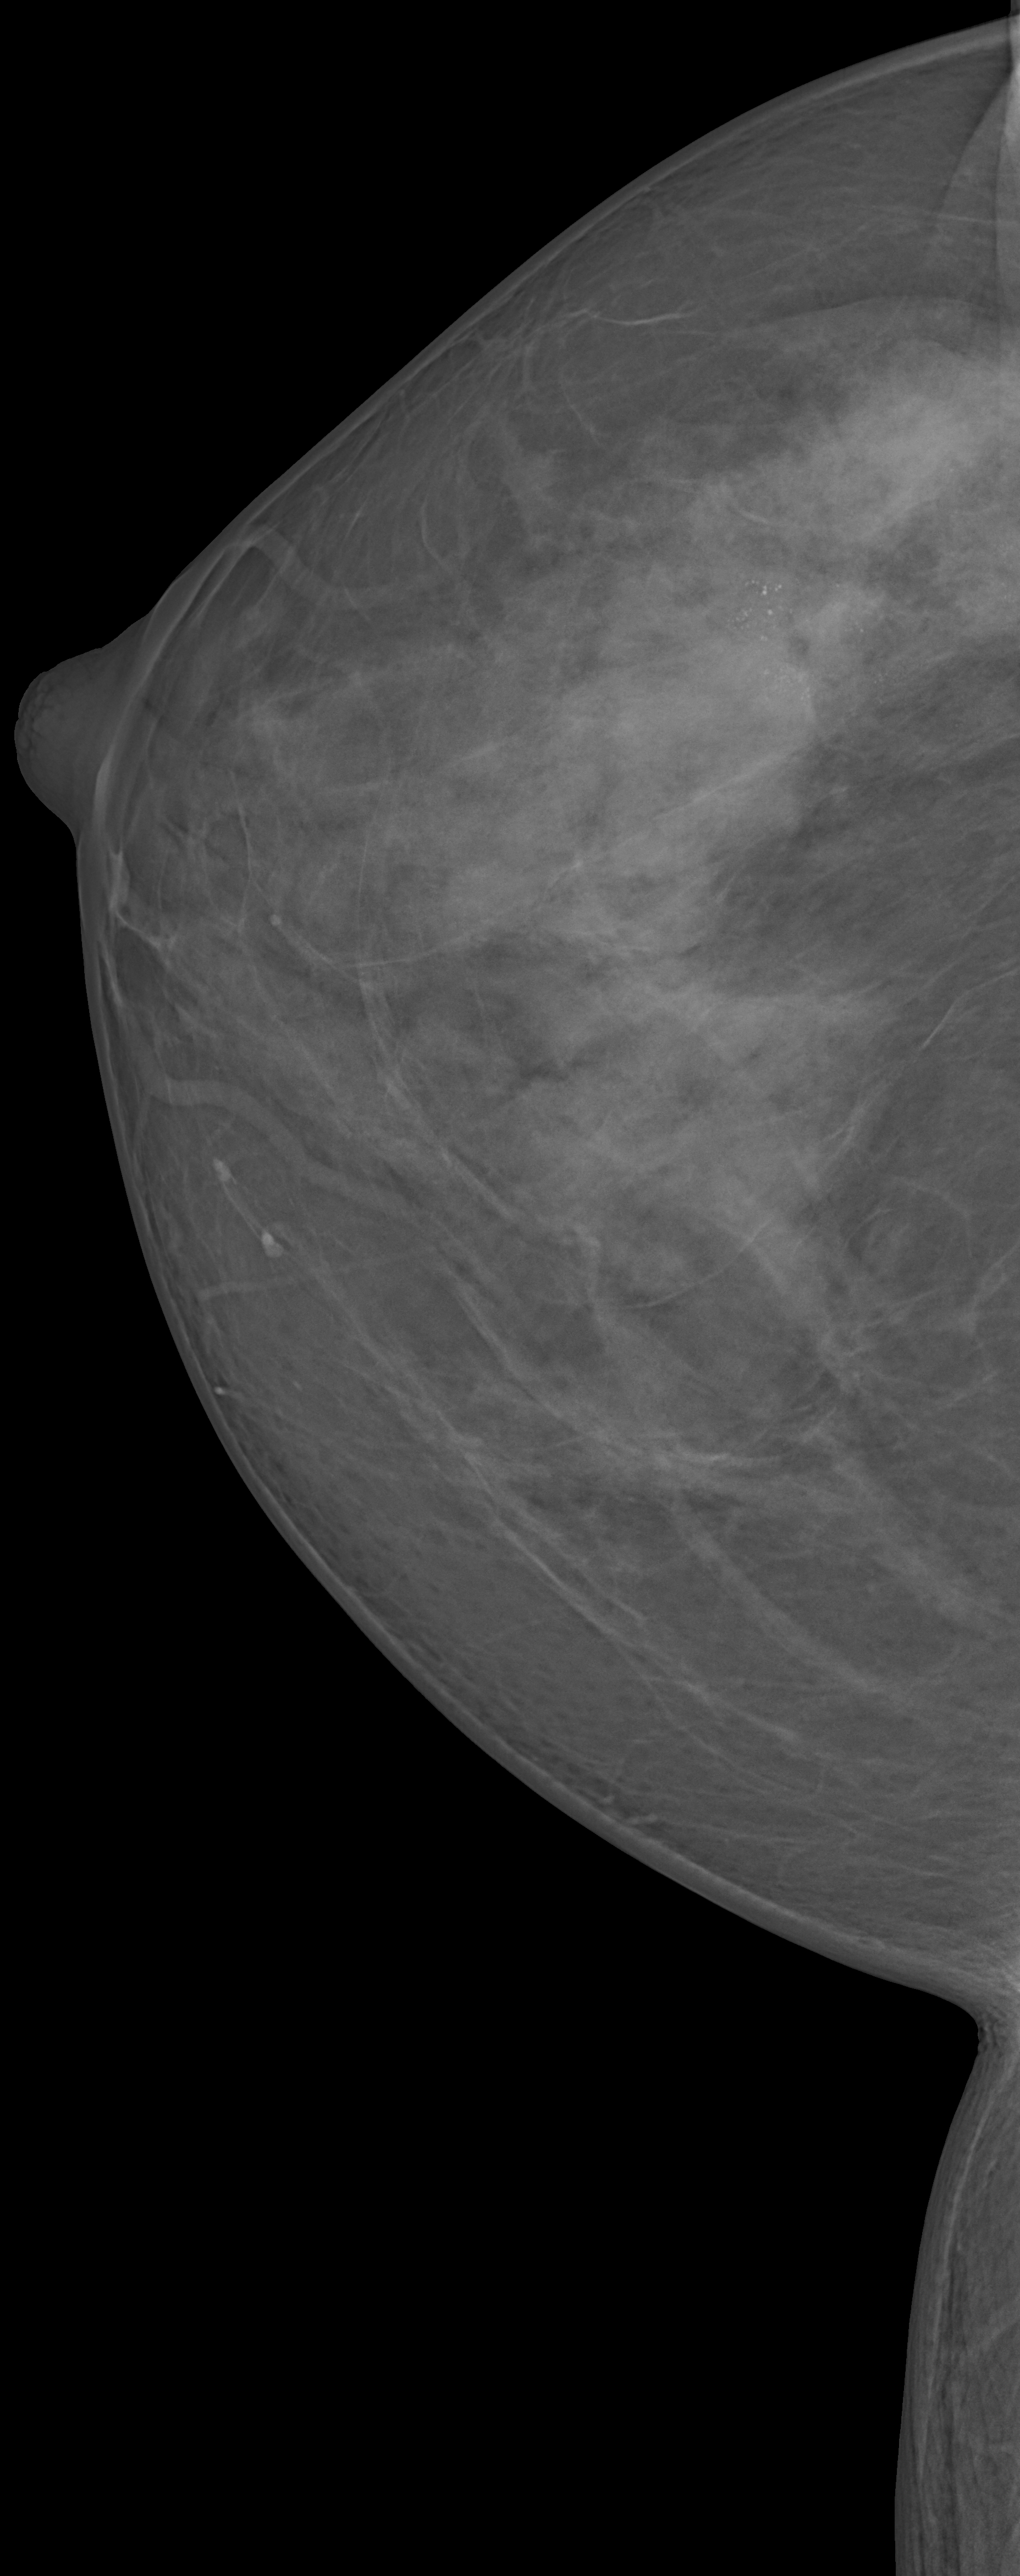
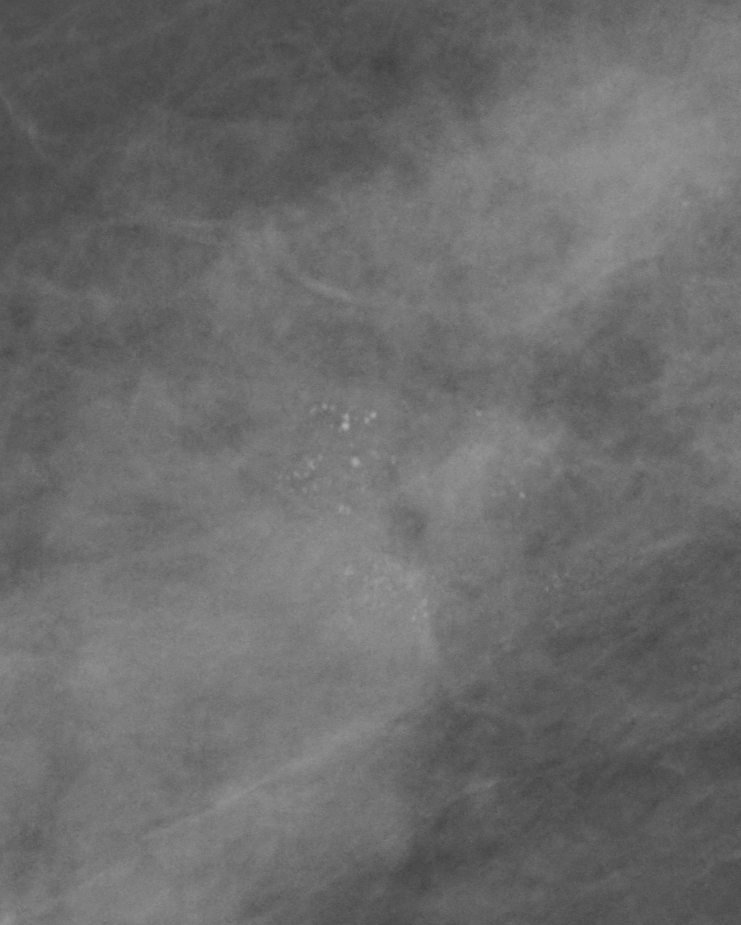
Right CC mammogram.
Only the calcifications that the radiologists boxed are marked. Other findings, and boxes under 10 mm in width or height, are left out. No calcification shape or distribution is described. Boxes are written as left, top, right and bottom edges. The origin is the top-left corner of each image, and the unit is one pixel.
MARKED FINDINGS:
In image 1, one box marks microcalcifications, at {"left": 682, "top": 549, "right": 909, "bottom": 747}.
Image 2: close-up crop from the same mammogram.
In image 2, the box around the marked calcifications lies at {"left": 196, "top": 346, "right": 608, "bottom": 708}.